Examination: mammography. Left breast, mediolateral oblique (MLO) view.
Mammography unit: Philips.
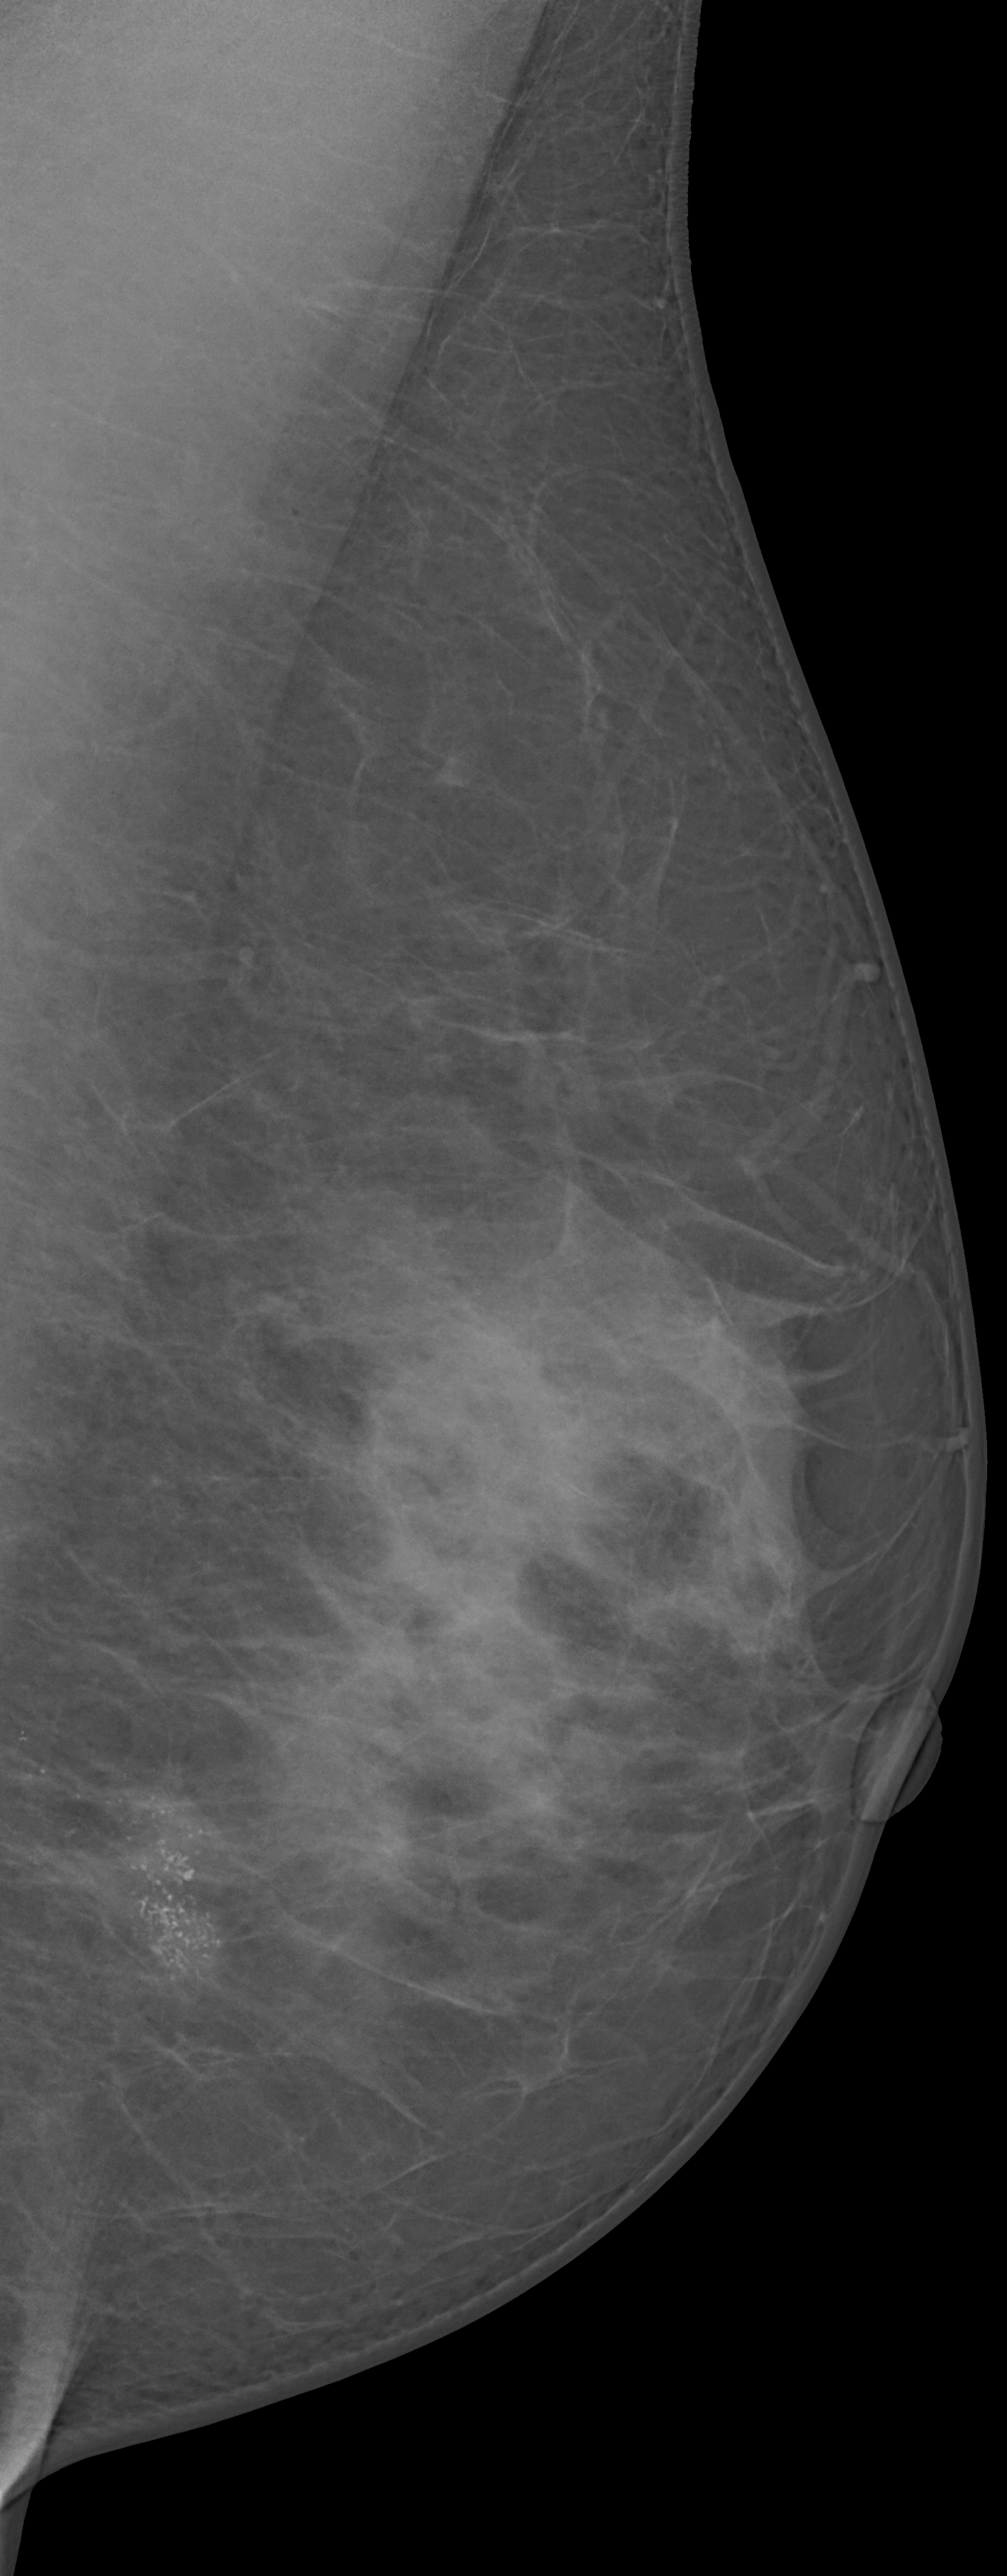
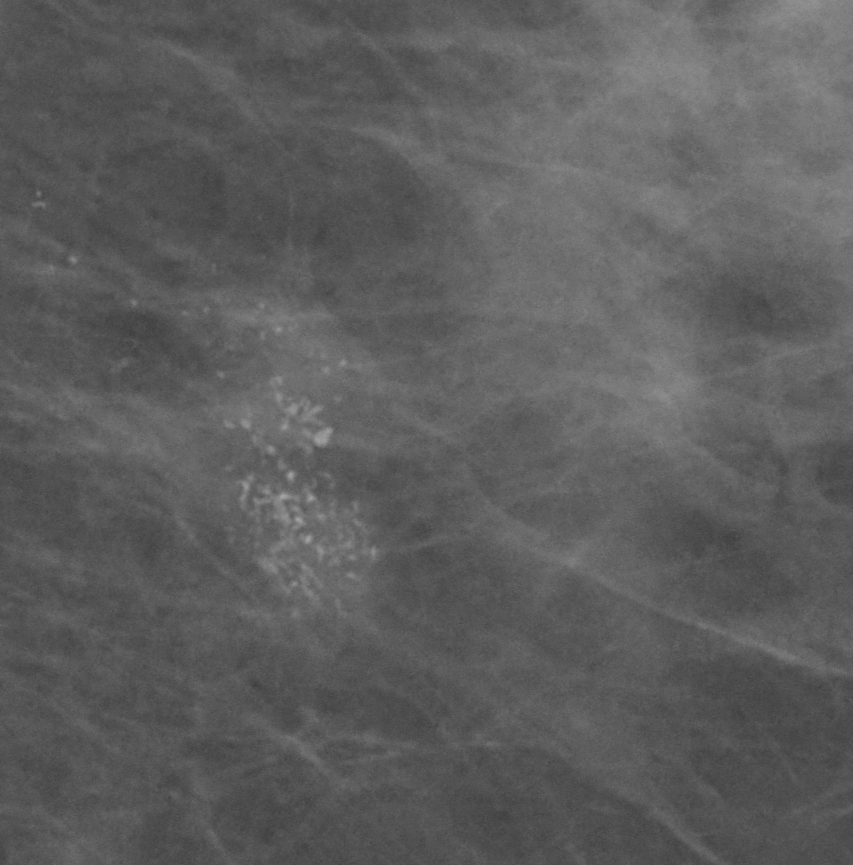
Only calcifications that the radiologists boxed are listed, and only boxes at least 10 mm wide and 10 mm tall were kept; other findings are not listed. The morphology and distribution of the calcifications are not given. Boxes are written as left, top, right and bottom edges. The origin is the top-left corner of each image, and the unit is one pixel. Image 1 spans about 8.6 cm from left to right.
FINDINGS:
In image 1, one box marks calcifications, at (left=8, top=1724, right=234, bottom=1995).
The box measures about 19 x 23 mm (width x height).
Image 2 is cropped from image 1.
In image 2, the box around the marked calcifications lies at (left=14, top=179, right=401, bottom=642).